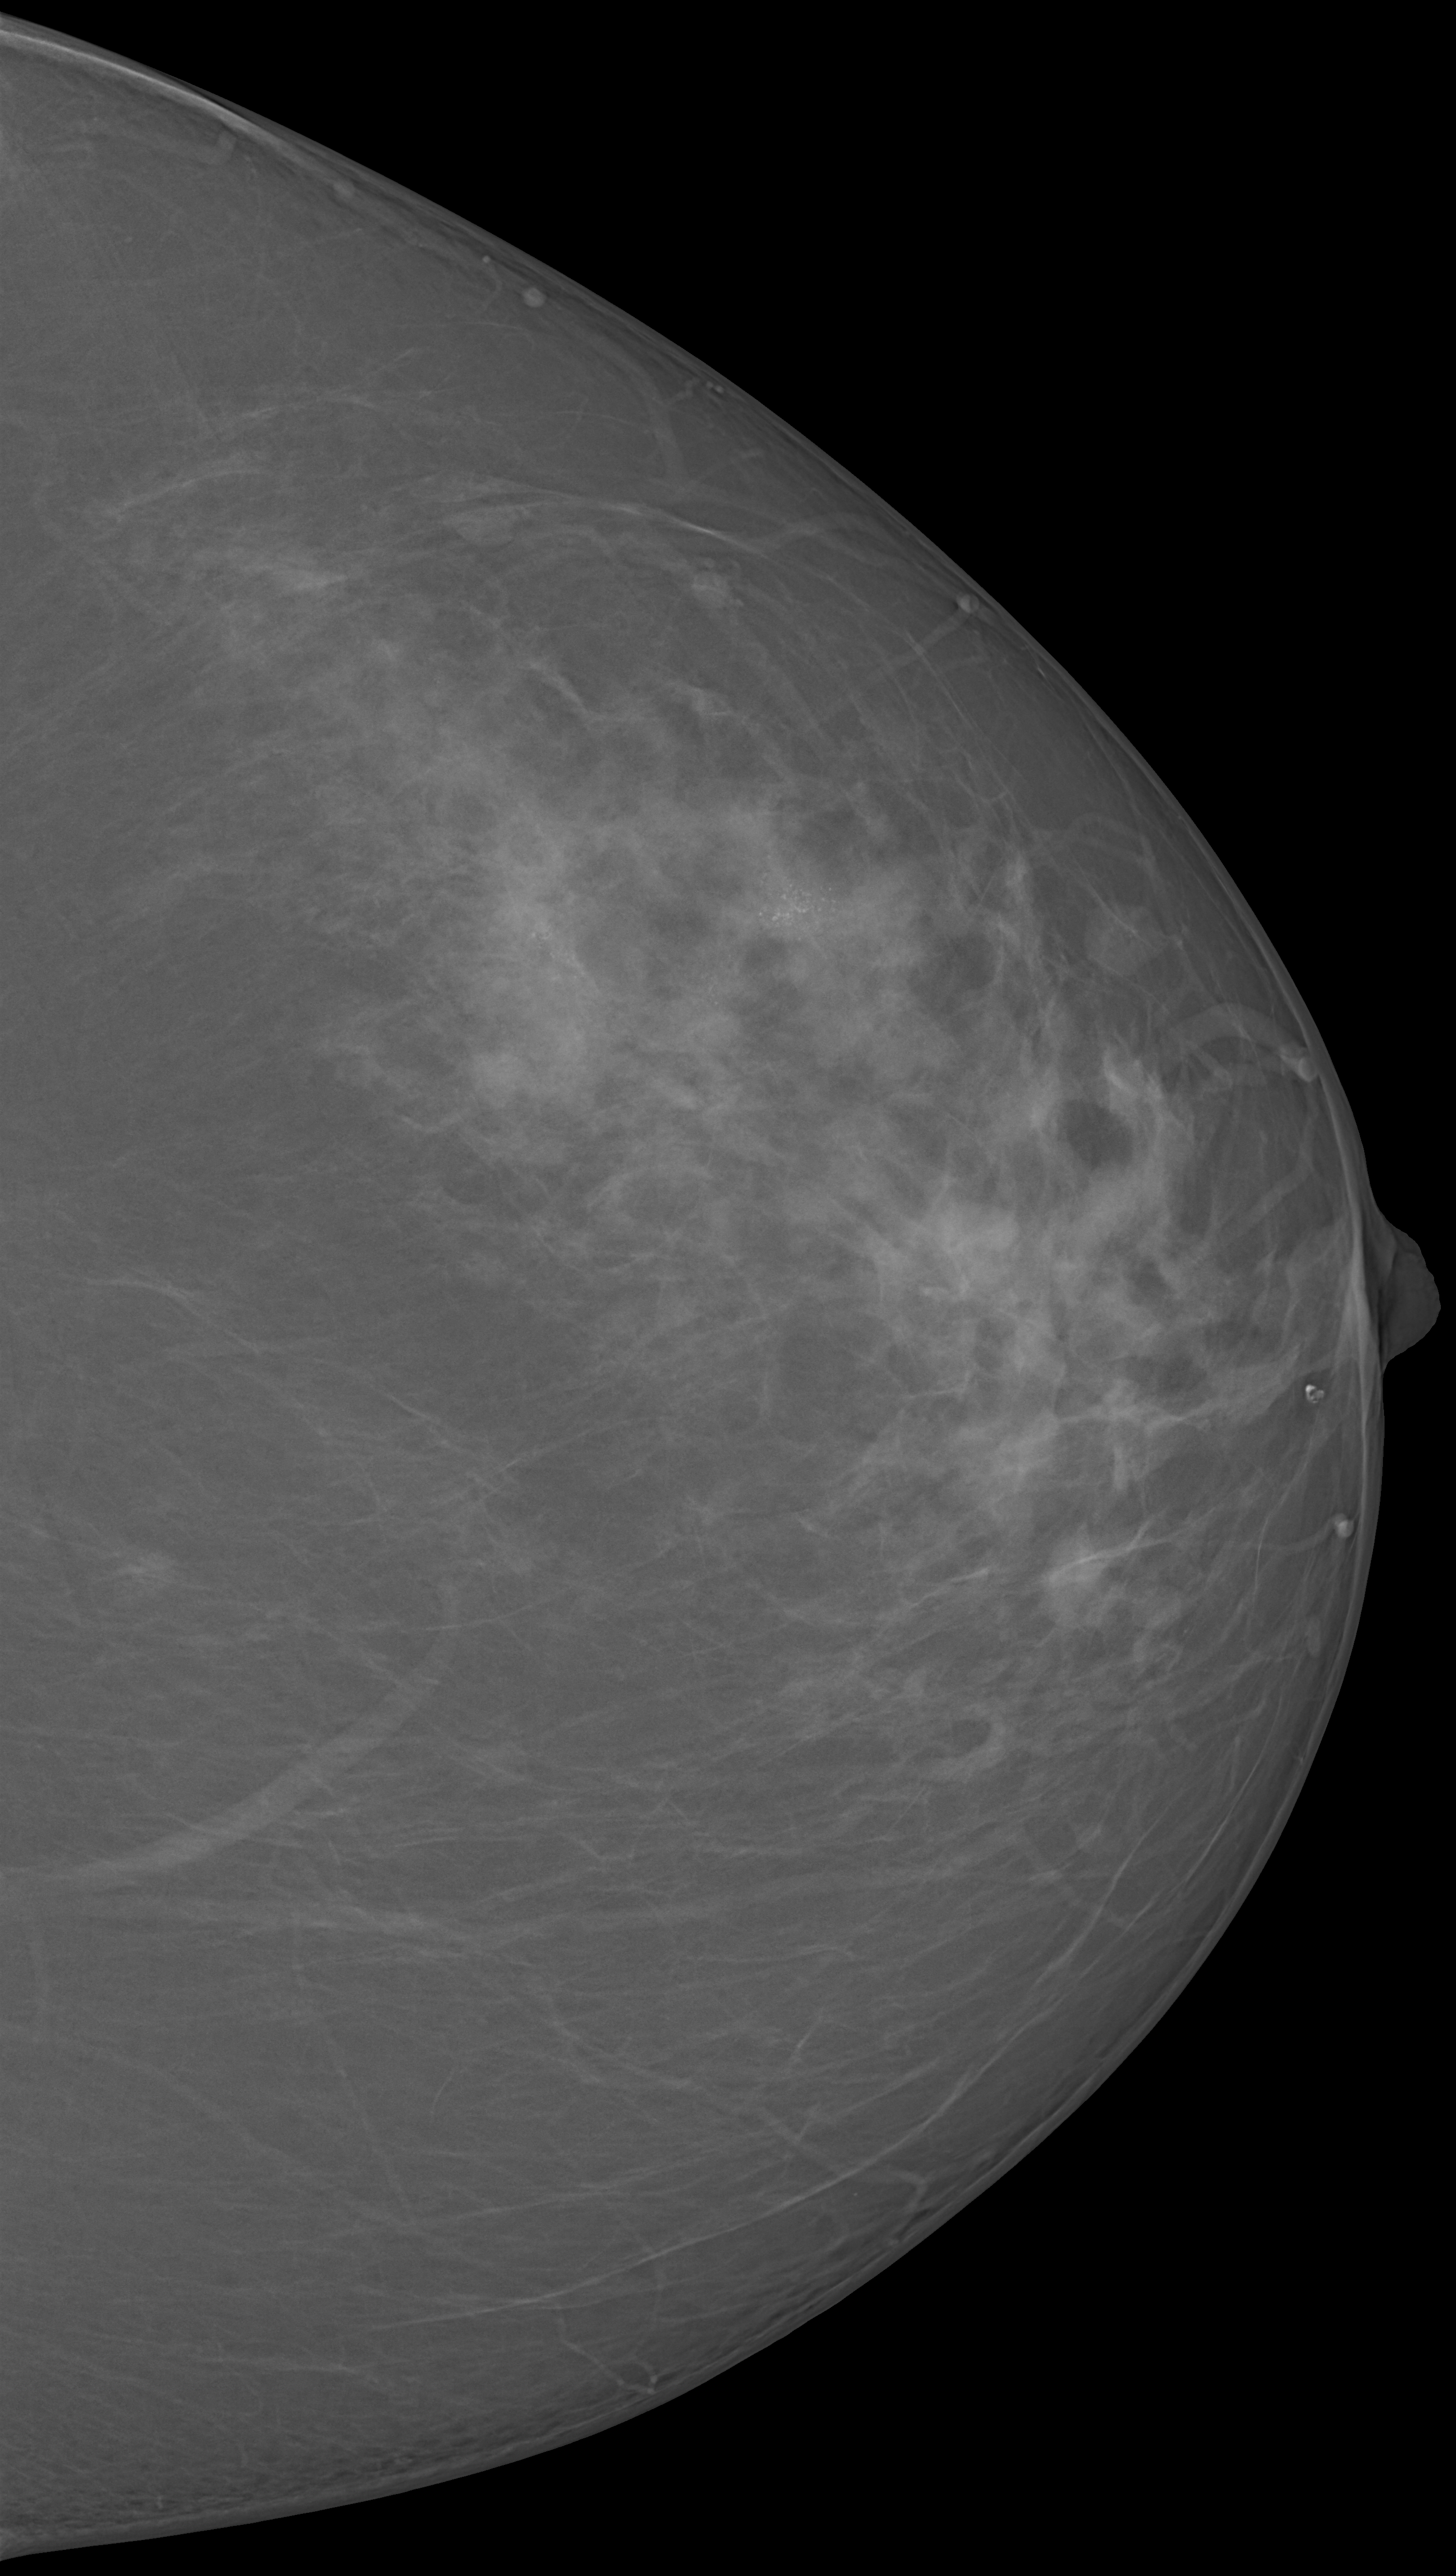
Digital mammography, left breast, CC projection.
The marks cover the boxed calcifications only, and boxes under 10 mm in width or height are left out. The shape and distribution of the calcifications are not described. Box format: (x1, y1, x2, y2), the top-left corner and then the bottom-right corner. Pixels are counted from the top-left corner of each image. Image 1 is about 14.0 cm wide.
The radiologists marked calcifications in image 1: (535, 877, 876, 1031).
The box measures about 33 x 15 mm (width x height).
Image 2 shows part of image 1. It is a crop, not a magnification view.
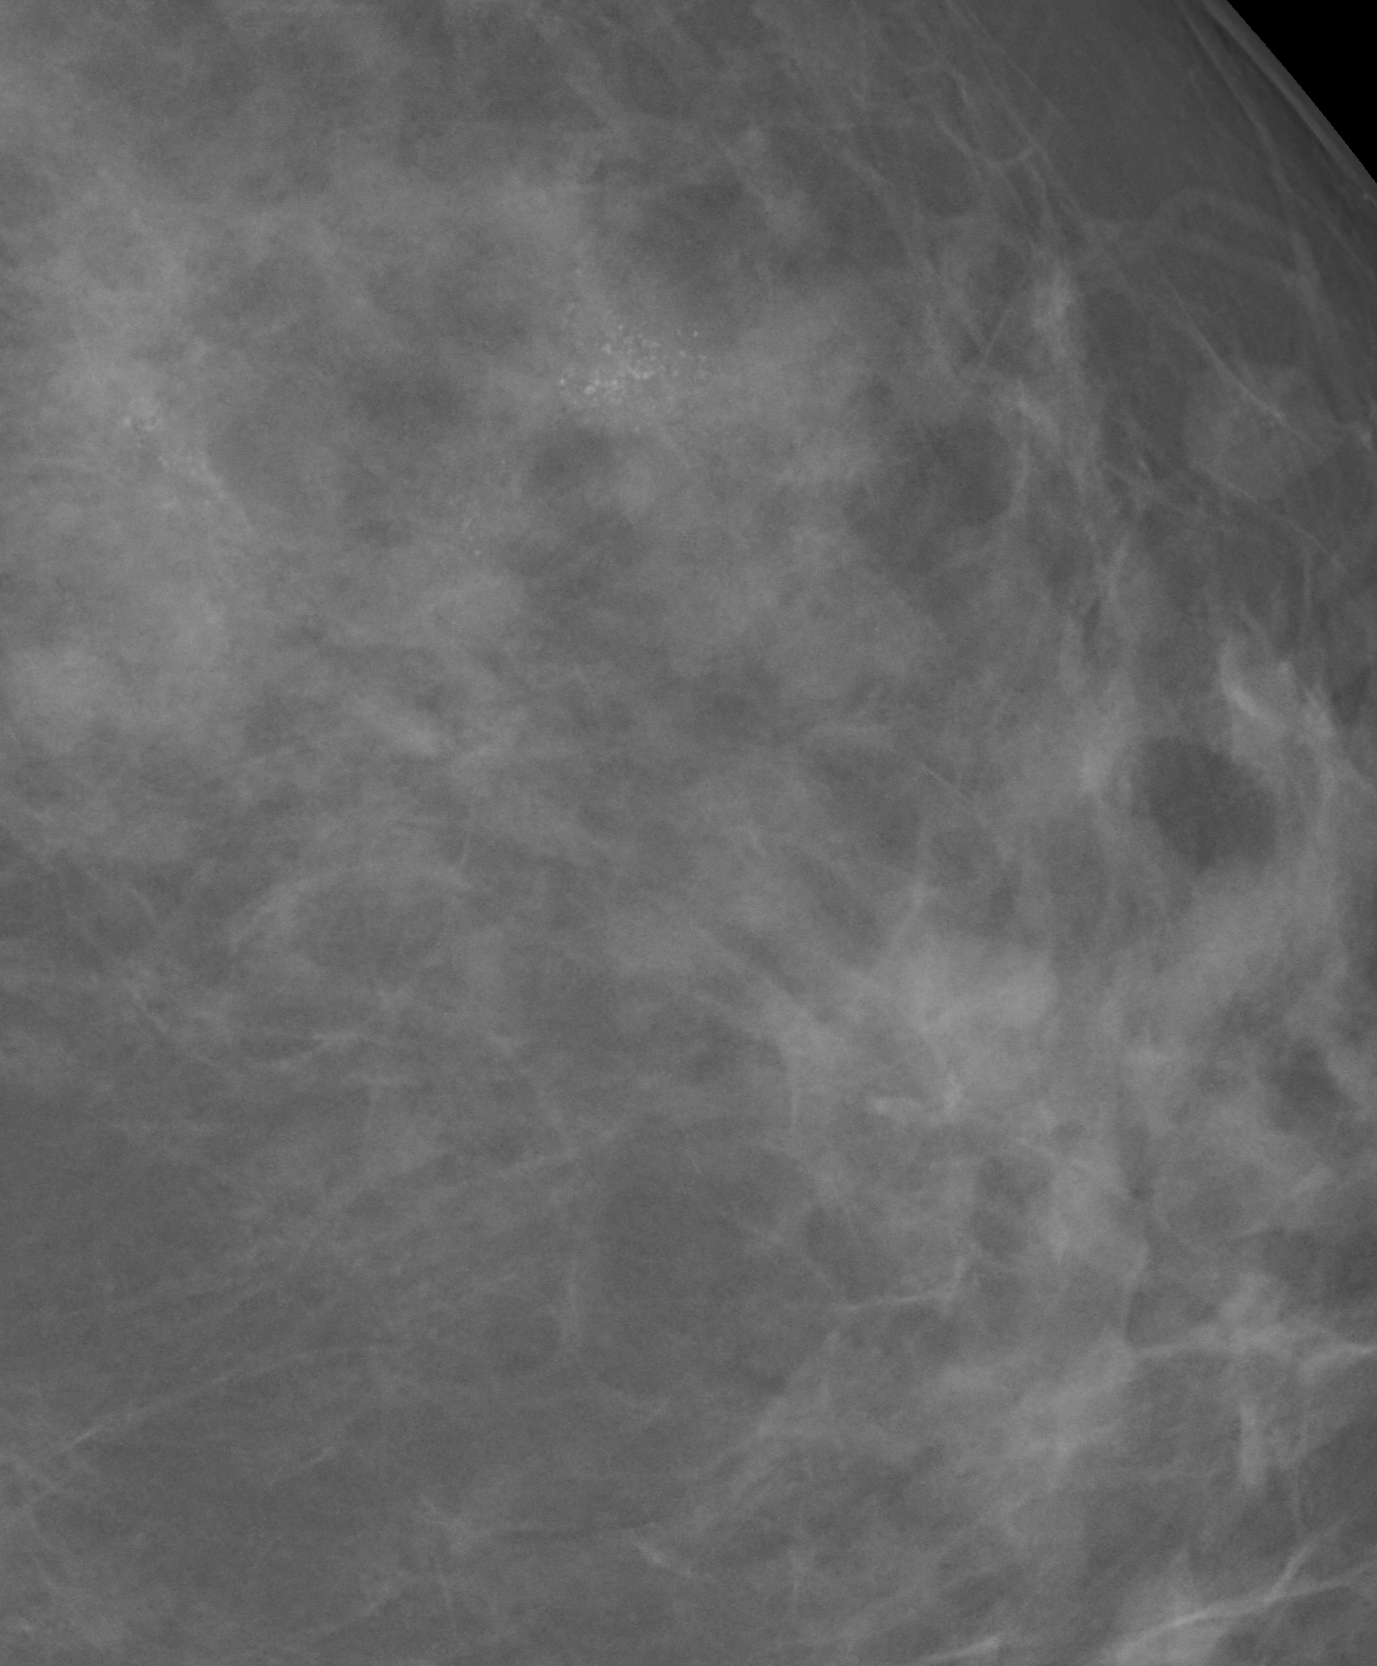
Calcifications are marked in image 2 (one box): (129, 311, 784, 606).